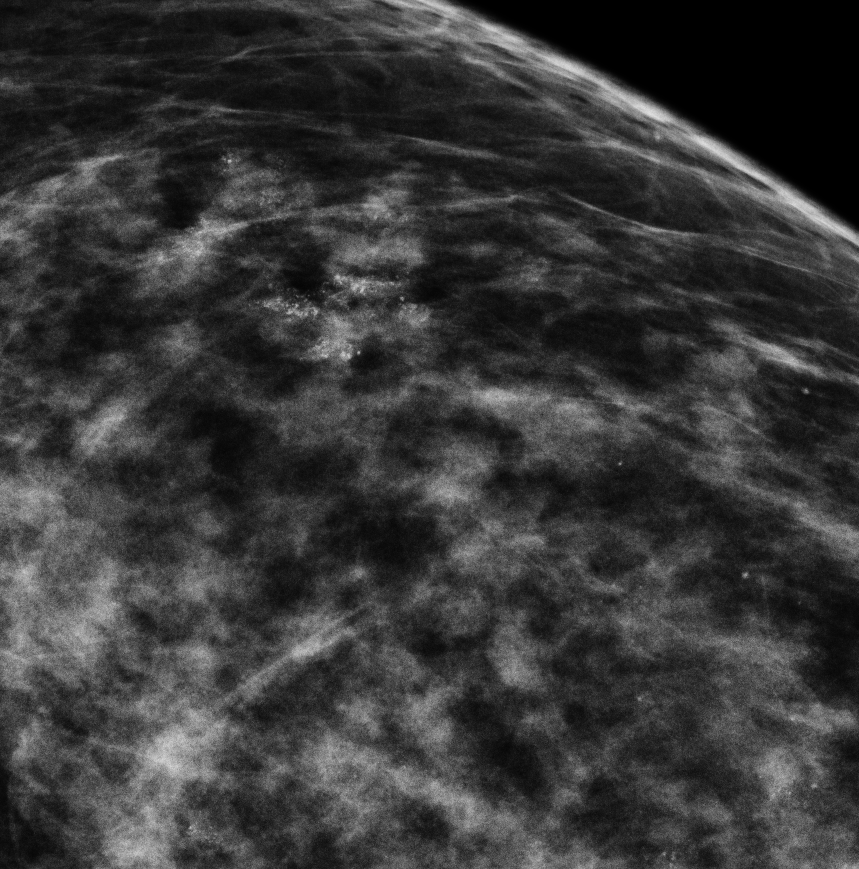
This image is cropped from a mammogram.
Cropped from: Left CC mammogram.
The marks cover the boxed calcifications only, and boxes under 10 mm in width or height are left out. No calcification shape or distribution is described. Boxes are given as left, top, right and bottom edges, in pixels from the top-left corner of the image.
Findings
The radiologists marked calcifications: {"left": 234, "top": 229, "right": 473, "bottom": 385}.